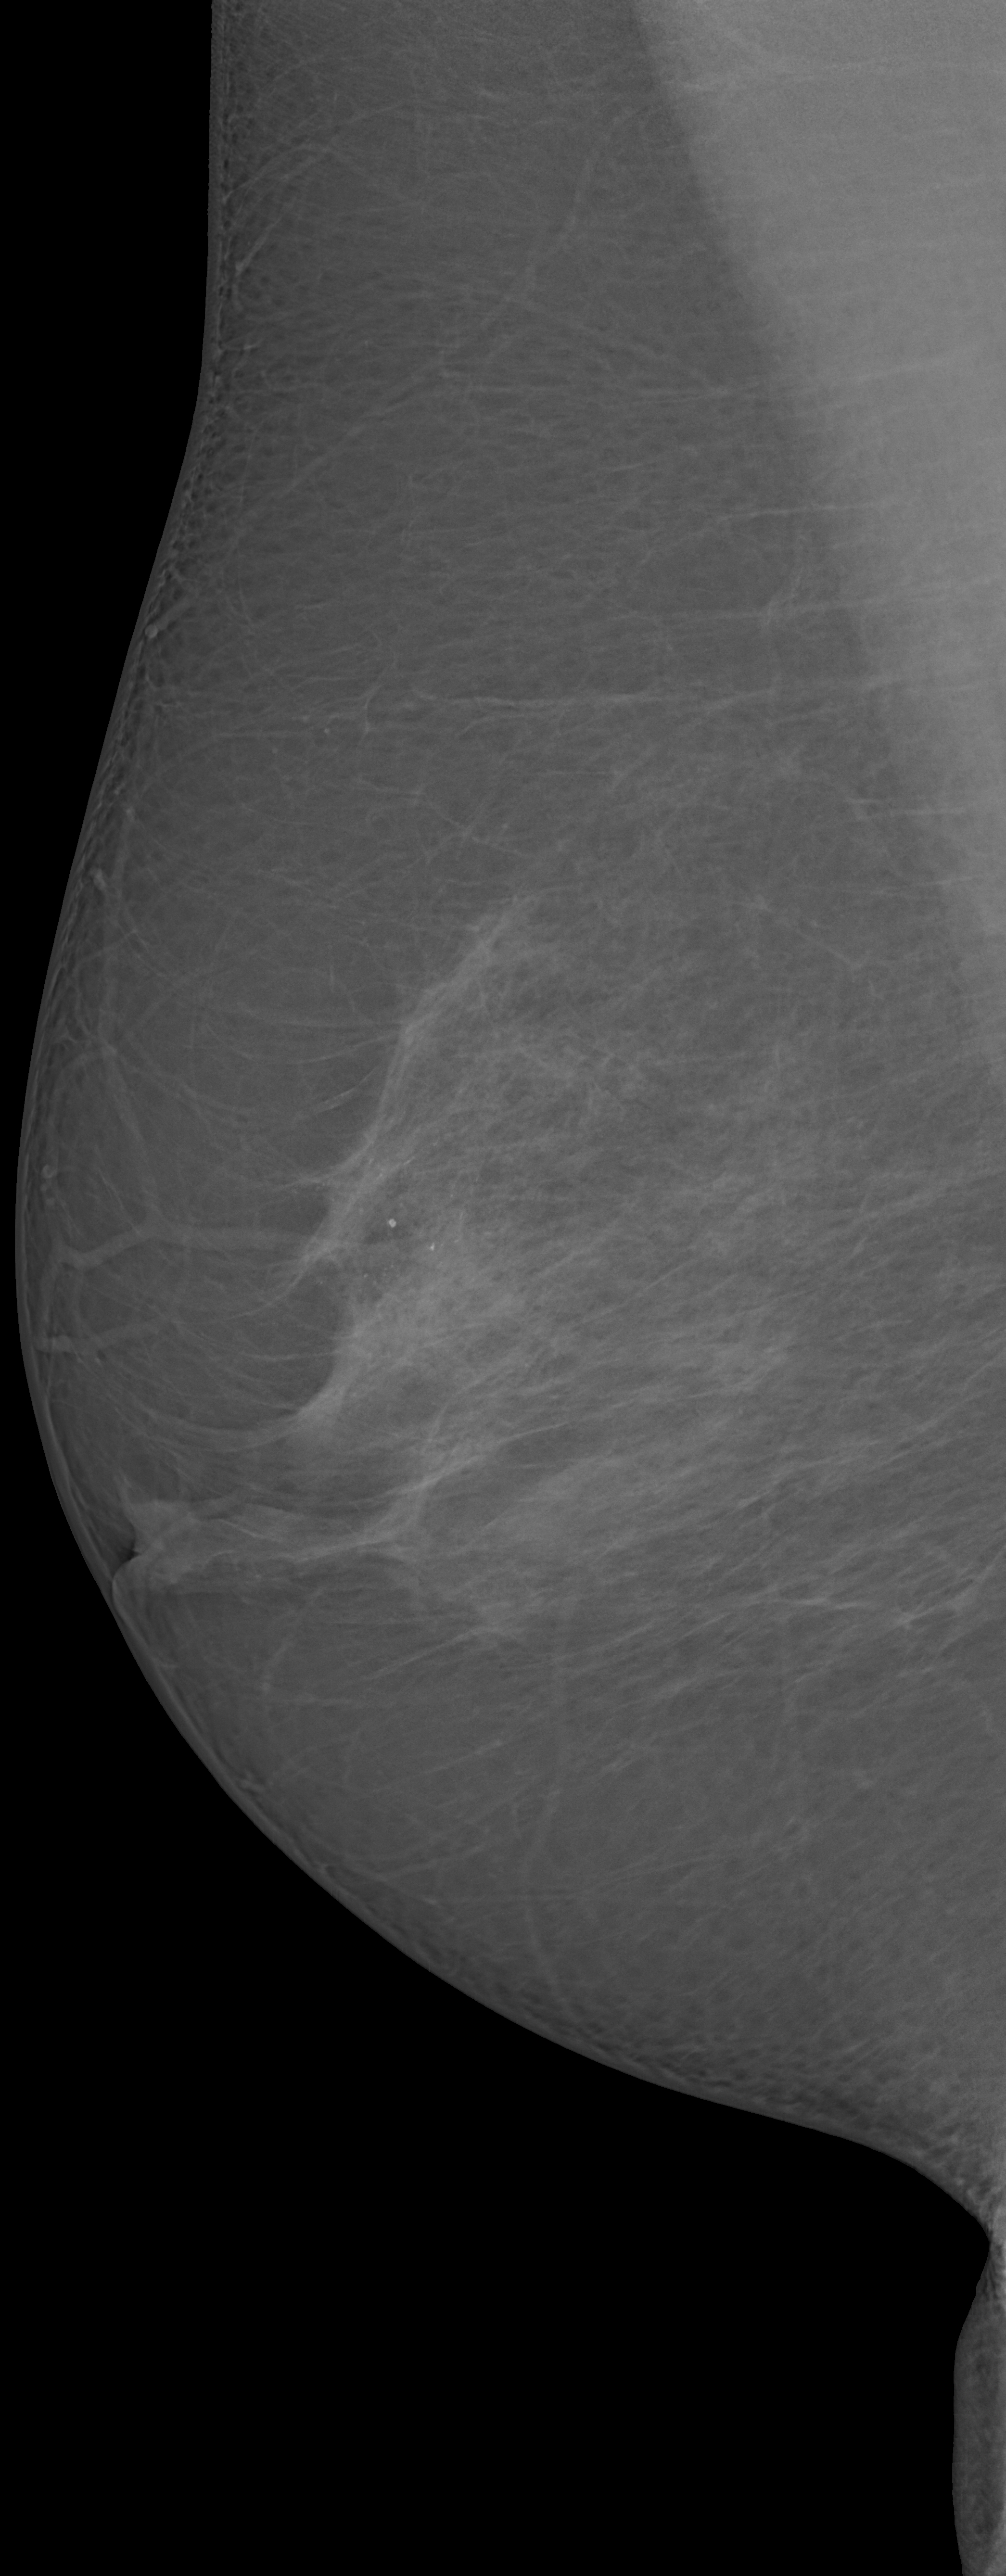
Mediolateral oblique (MLO) view, right breast, digital mammogram.
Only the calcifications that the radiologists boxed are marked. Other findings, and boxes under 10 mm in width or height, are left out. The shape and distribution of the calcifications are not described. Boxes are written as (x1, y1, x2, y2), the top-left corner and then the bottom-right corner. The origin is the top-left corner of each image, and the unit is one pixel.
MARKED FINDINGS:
Microcalcifications are marked in image 1 (one box): (313, 1149, 482, 1306).
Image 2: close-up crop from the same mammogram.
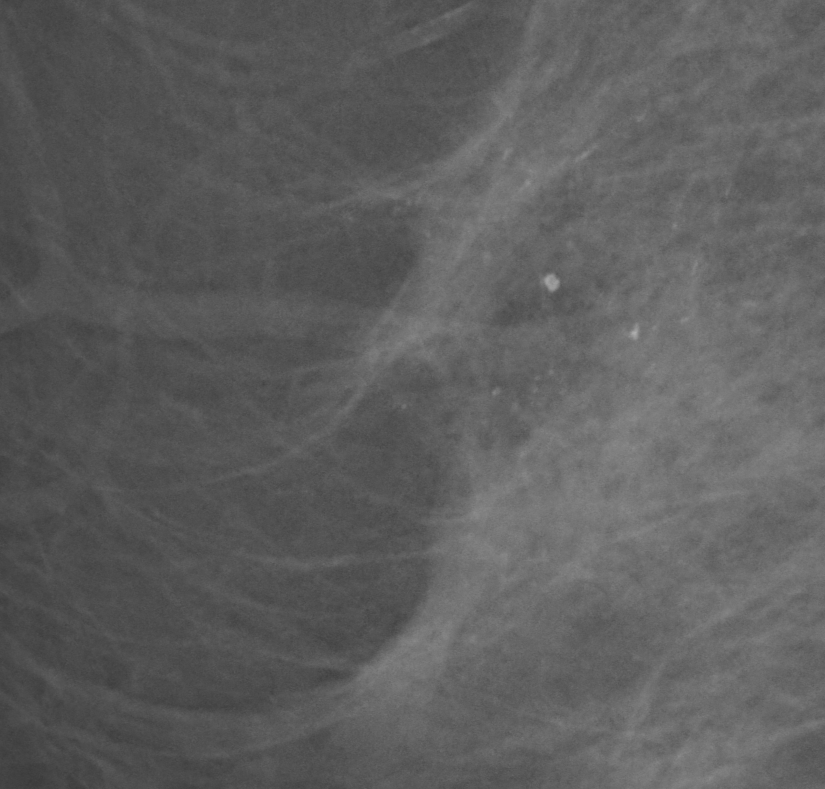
The radiologists marked microcalcifications in image 2: (387, 128, 737, 455).